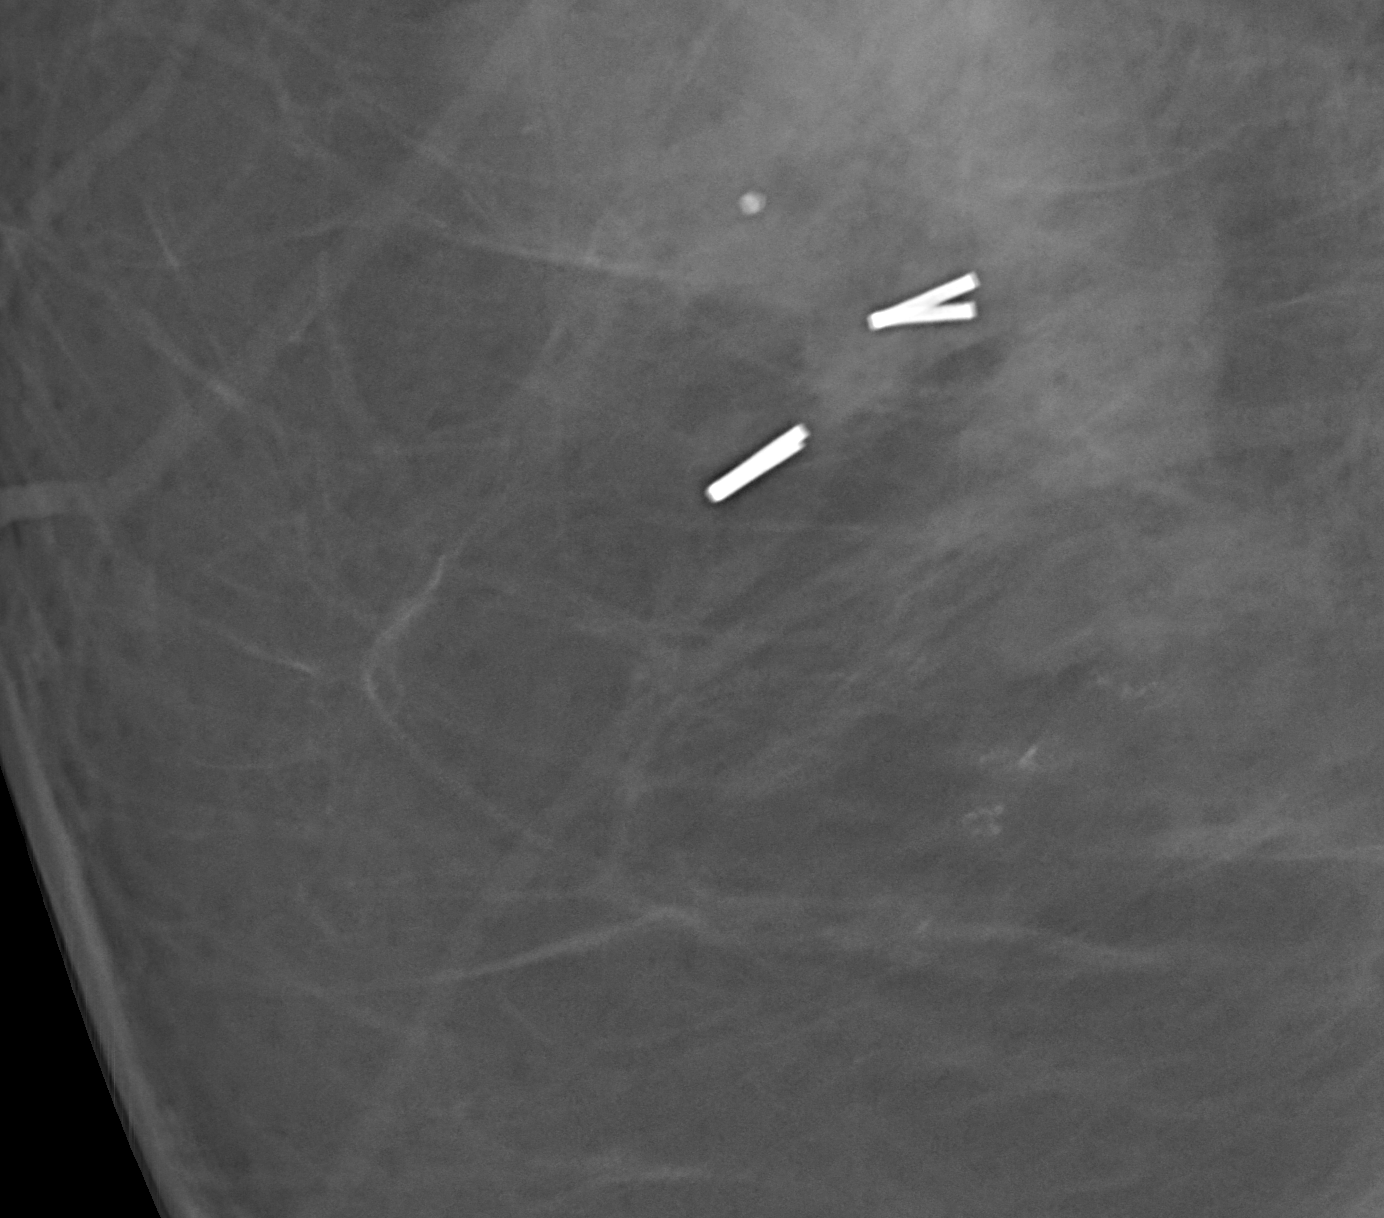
Part of a mammogram, cropped from the full view.
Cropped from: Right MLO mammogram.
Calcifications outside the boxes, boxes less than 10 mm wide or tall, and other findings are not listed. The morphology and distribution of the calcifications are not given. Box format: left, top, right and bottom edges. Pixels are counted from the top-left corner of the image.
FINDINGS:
Calcifications are marked (one box): {"left": 830, "top": 641, "right": 1187, "bottom": 987}.